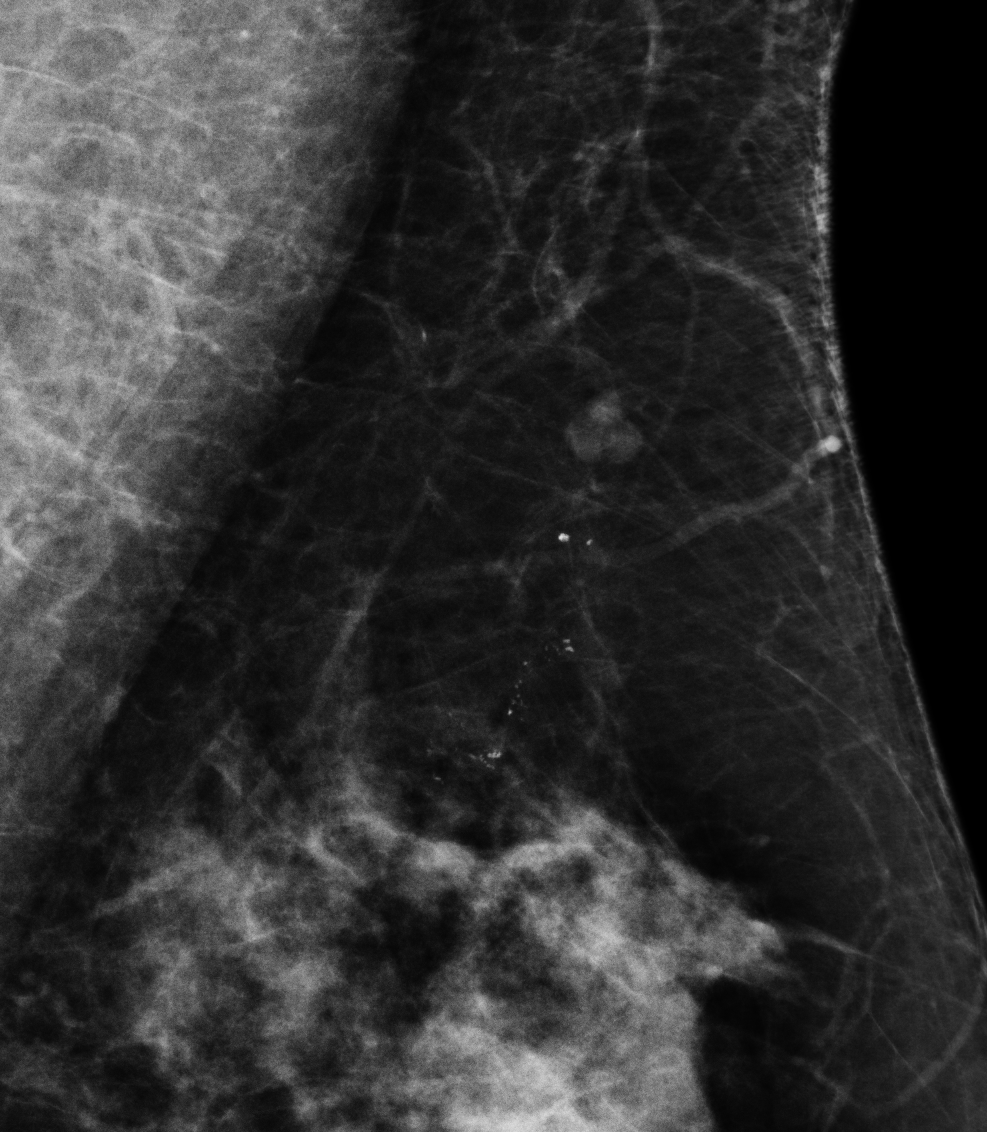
This image is cropped from a mammogram.
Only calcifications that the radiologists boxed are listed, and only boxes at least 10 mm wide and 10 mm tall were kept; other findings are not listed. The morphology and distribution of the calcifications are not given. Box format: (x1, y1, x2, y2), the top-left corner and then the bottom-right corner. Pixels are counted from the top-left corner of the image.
Marked microcalcifications: (405, 487, 627, 832)